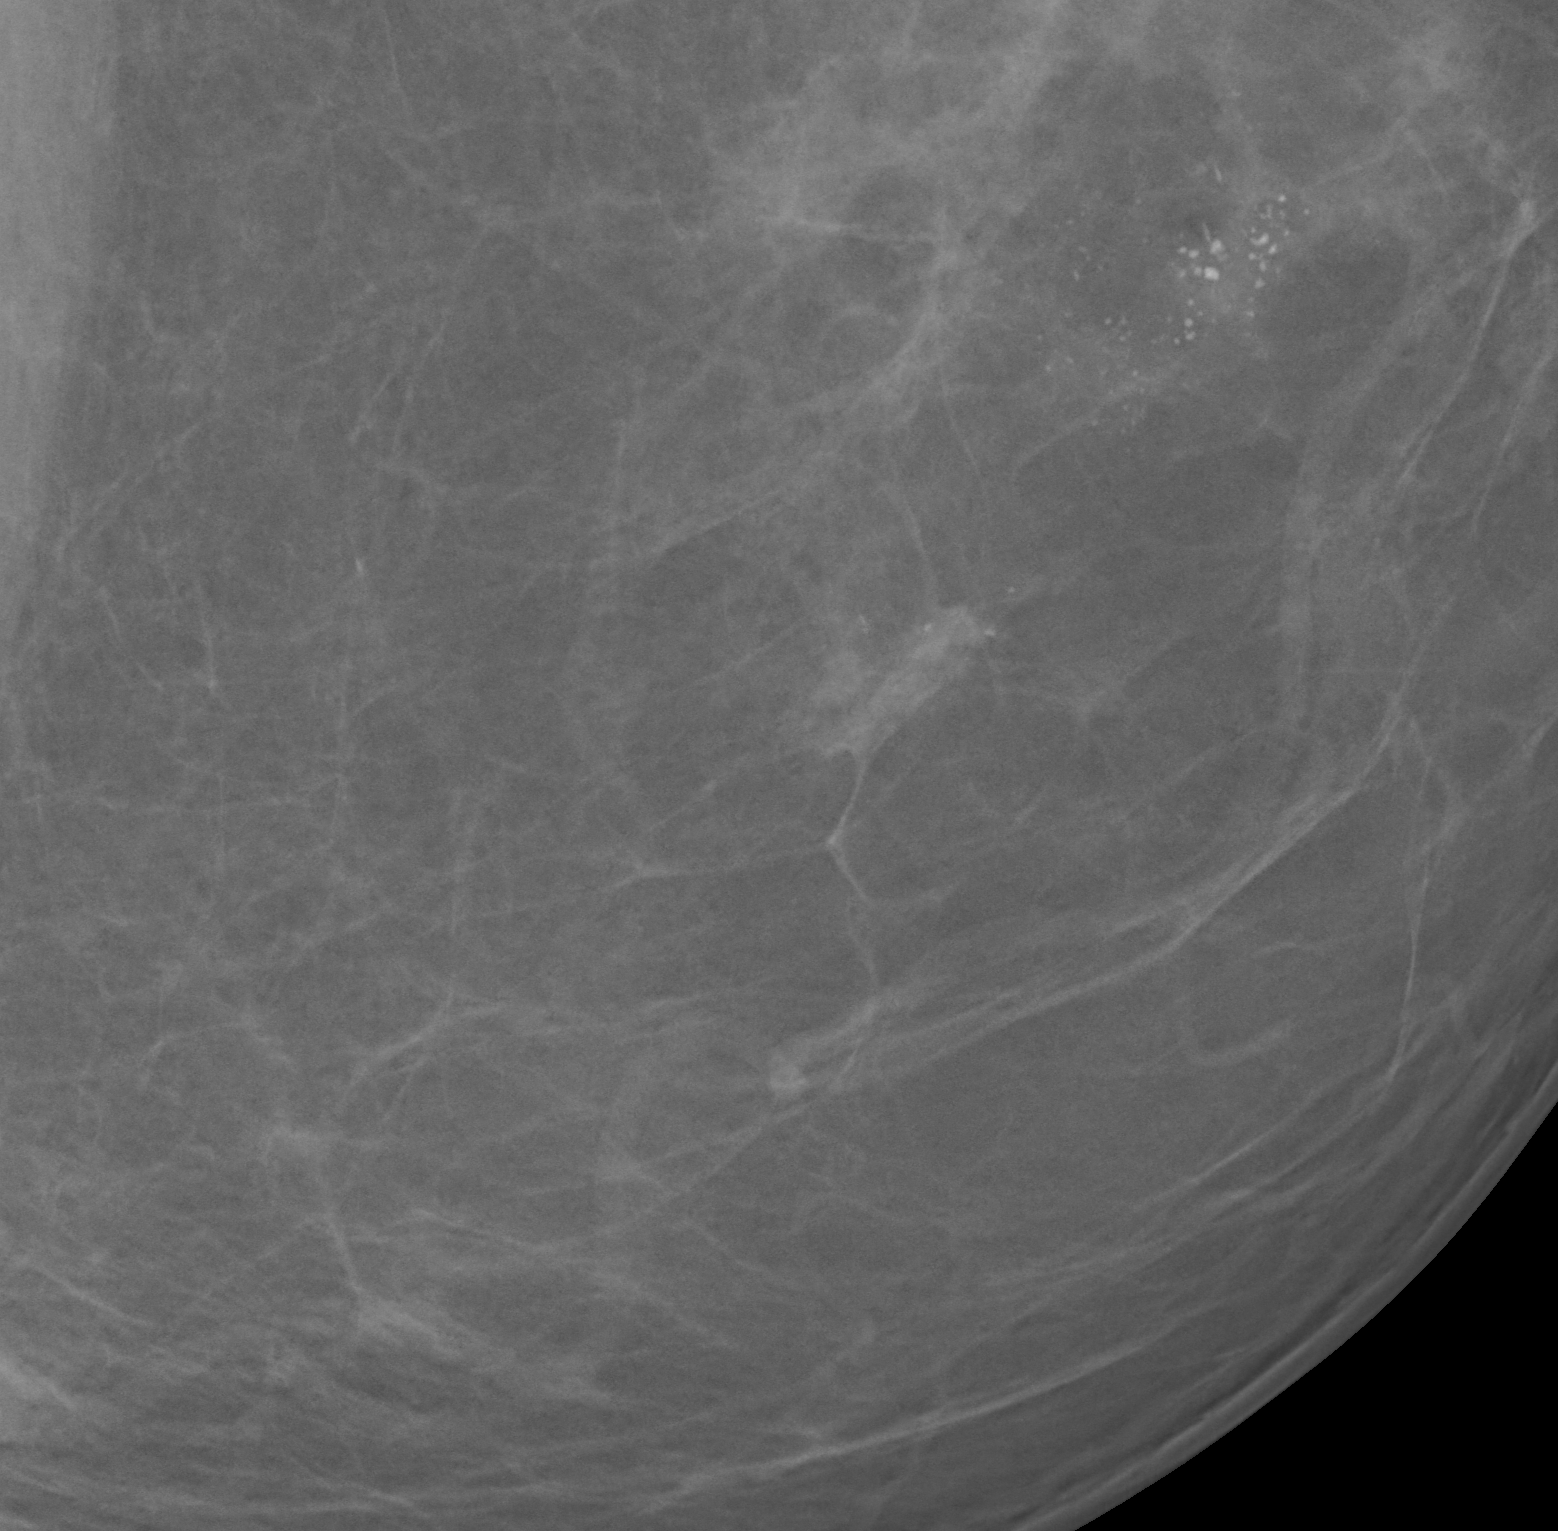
This image is cropped from a mammogram.
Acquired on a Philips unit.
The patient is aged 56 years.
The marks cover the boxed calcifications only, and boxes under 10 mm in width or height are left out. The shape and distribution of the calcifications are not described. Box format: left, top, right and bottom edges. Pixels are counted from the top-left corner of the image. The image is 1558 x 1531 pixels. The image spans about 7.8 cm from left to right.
{"finding": "microcalcifications", "boxes": [{"left": 729, "top": 65, "right": 1353, "bottom": 771}], "box_sizes": ["31 x 35 mm"]}